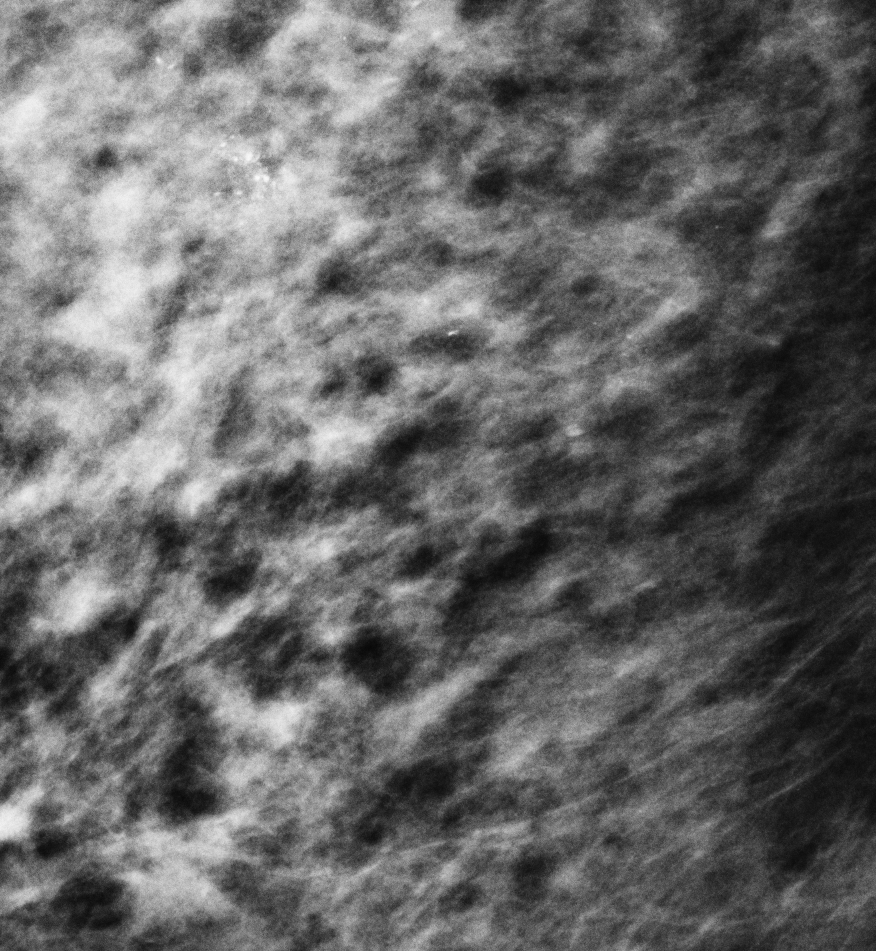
Part of a mammogram, cropped from the full view.
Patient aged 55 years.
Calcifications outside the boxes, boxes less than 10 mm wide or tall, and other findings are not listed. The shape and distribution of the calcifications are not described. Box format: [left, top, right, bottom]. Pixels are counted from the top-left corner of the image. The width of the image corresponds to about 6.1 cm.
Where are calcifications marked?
Calcifications are marked (one box): [108, 39, 332, 229].
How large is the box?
The box measures about 16 x 13 mm (width x height).